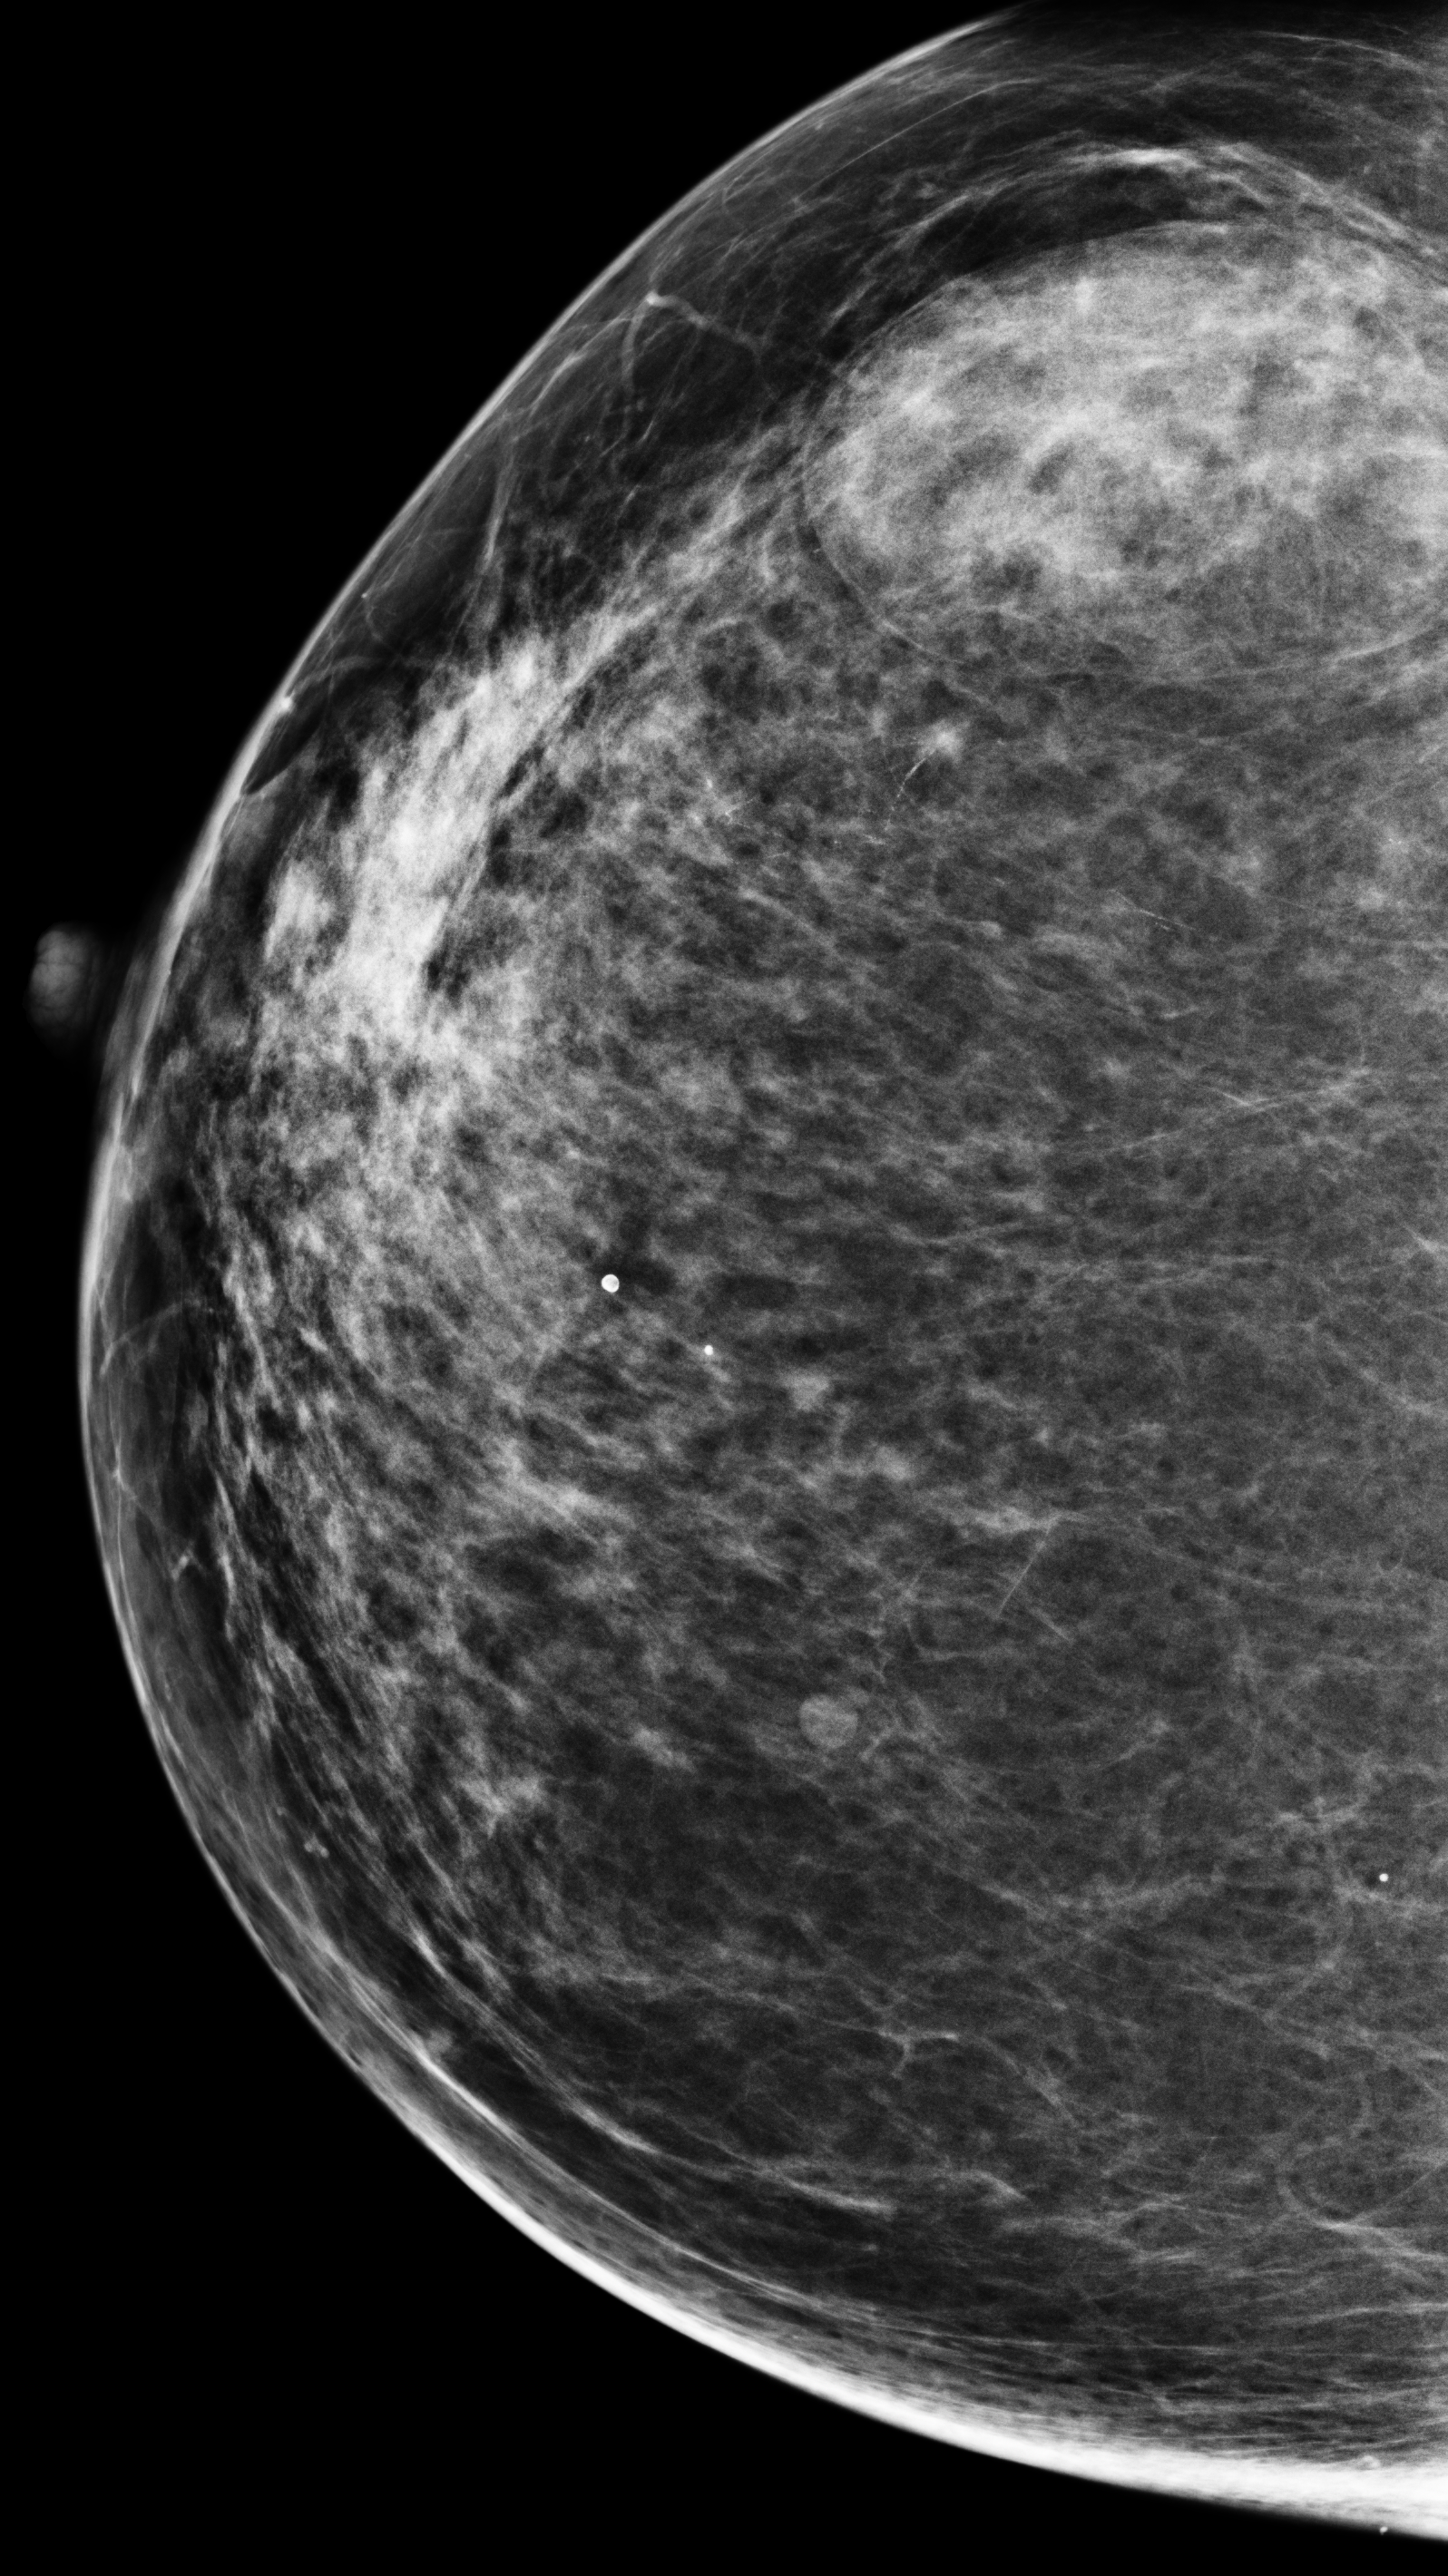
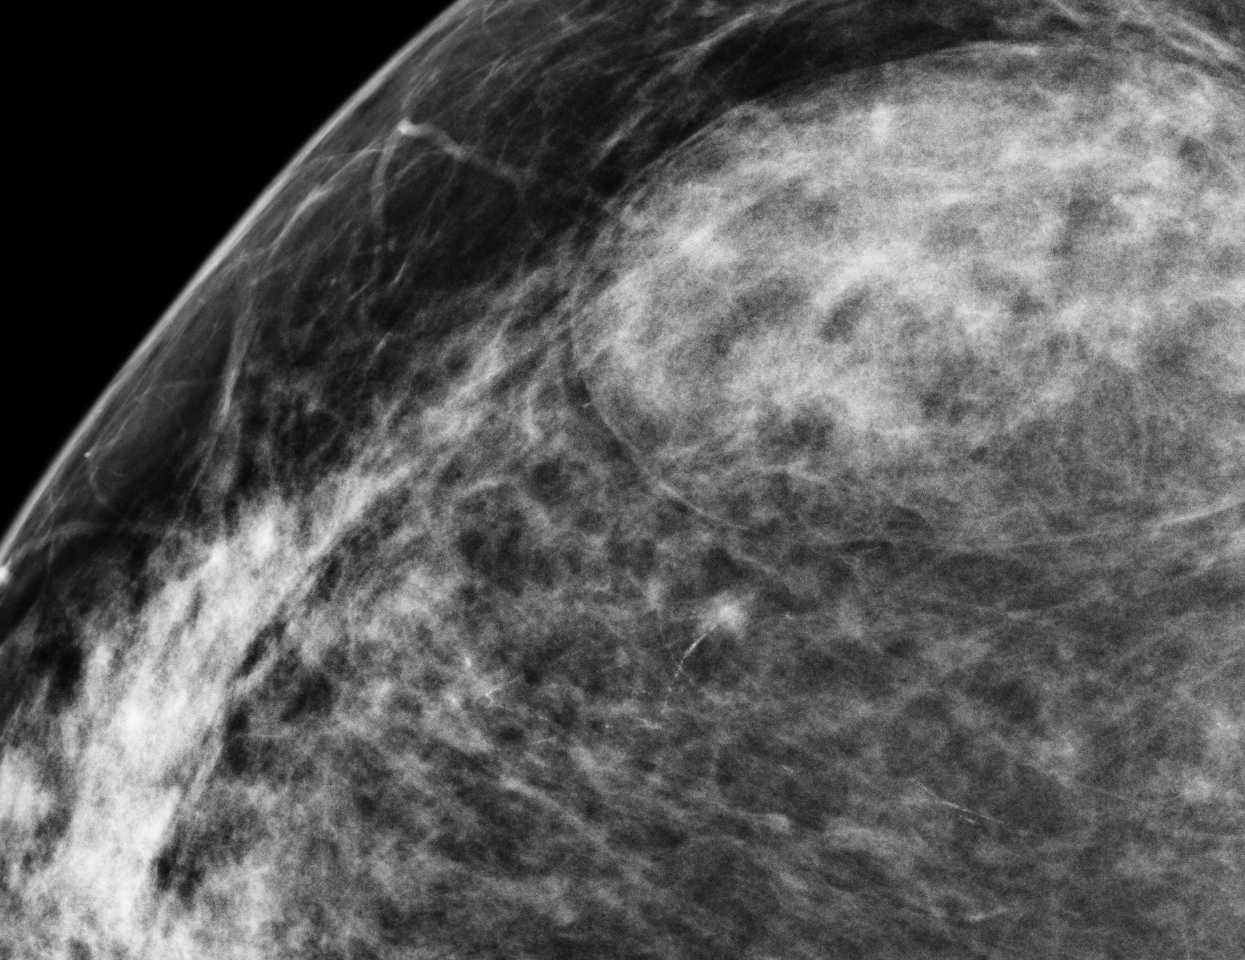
Craniocaudal view, right breast, digital mammogram.
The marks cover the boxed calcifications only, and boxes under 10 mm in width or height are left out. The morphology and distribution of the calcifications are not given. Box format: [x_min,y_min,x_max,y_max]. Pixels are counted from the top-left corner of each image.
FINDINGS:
Microcalcifications are marked in image 1 (one box): [669,670,1248,977].
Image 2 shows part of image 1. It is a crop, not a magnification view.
In image 2, the box around the marked calcifications lies at [423,537,1062,875].